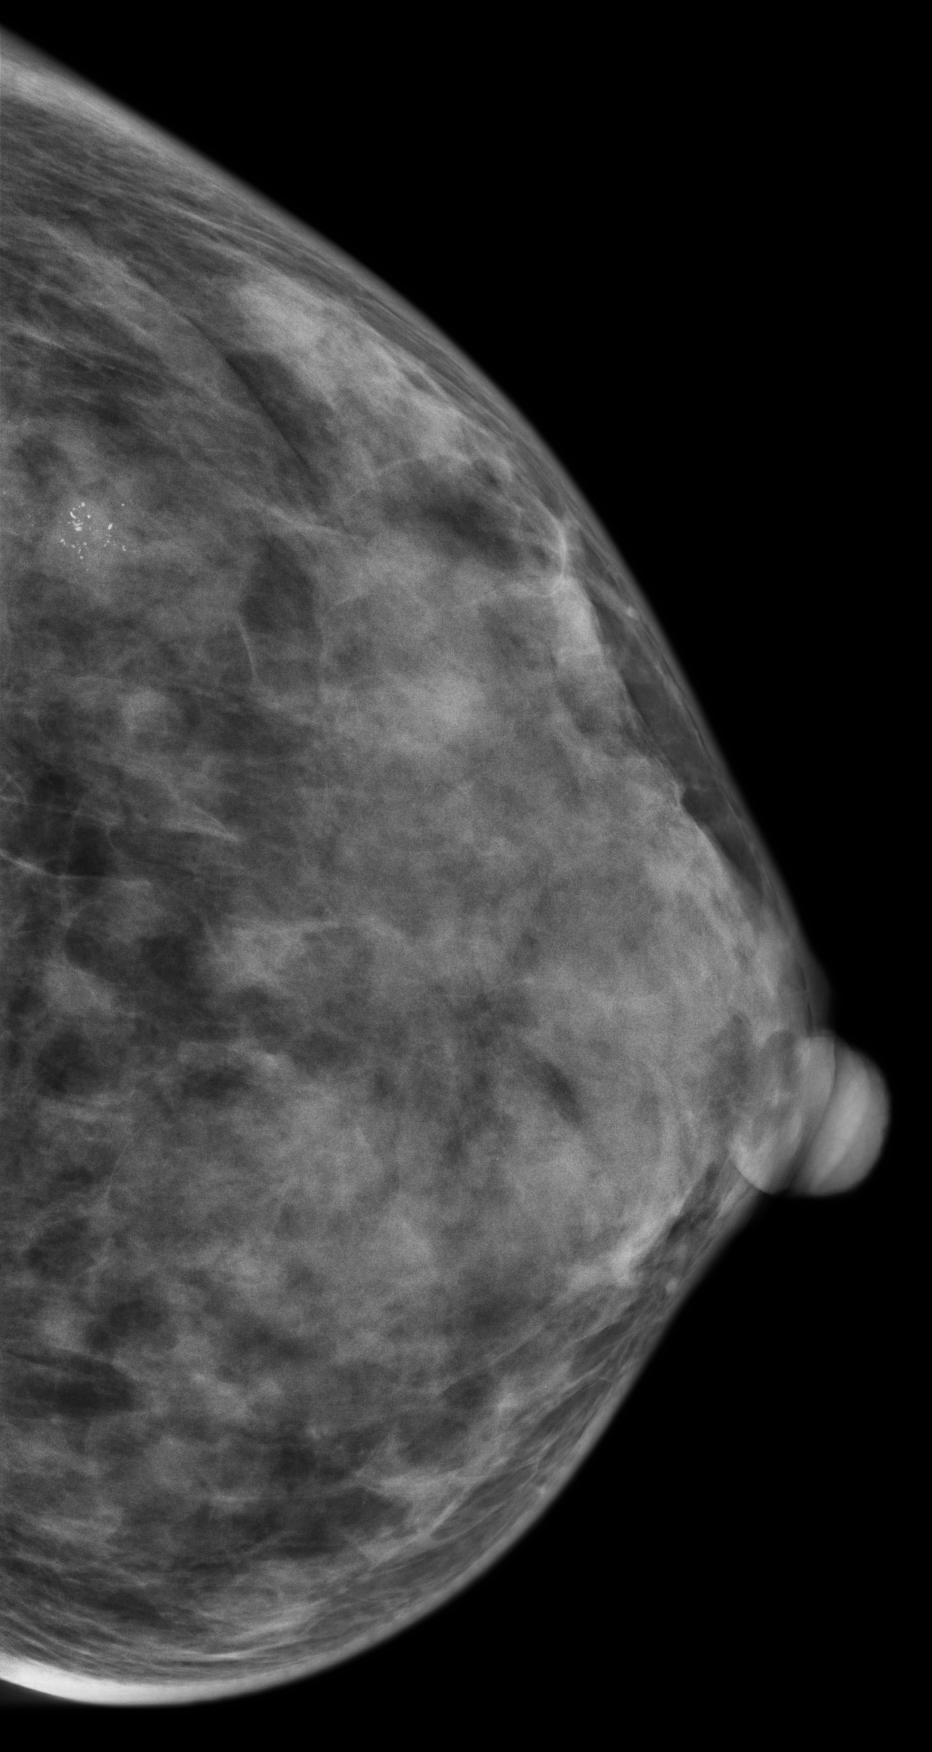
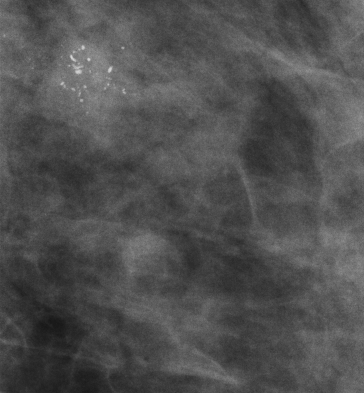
This is the craniocaudal (CC) view of the left breast.
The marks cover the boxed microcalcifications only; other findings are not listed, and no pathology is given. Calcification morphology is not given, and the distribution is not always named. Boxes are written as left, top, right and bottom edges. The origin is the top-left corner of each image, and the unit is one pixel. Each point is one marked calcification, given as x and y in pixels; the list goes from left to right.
{"image": 1, "finding": "cluster of microcalcifications", "boxes": [{"left": 21, "top": 478, "right": 150, "bottom": 585}]}
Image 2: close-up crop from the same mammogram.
{"image": 2, "finding": "cluster of microcalcifications", "boxes": [{"left": 21, "top": 21, "right": 150, "bottom": 128}], "calcification_count": 19, "calcifications": [{"x": 62, "y": 83}, {"x": 69, "y": 65}, {"x": 71, "y": 57}, {"x": 73, "y": 89}, {"x": 74, "y": 51}, {"x": 78, "y": 71}, {"x": 79, "y": 93}, {"x": 81, "y": 100}, {"x": 83, "y": 47}, {"x": 85, "y": 86}, {"x": 87, "y": 112}, {"x": 88, "y": 59}, {"x": 90, "y": 71}, {"x": 105, "y": 88}, {"x": 108, "y": 84}, {"x": 109, "y": 78}, {"x": 110, "y": 69}, {"x": 122, "y": 47}, {"x": 123, "y": 91}]}